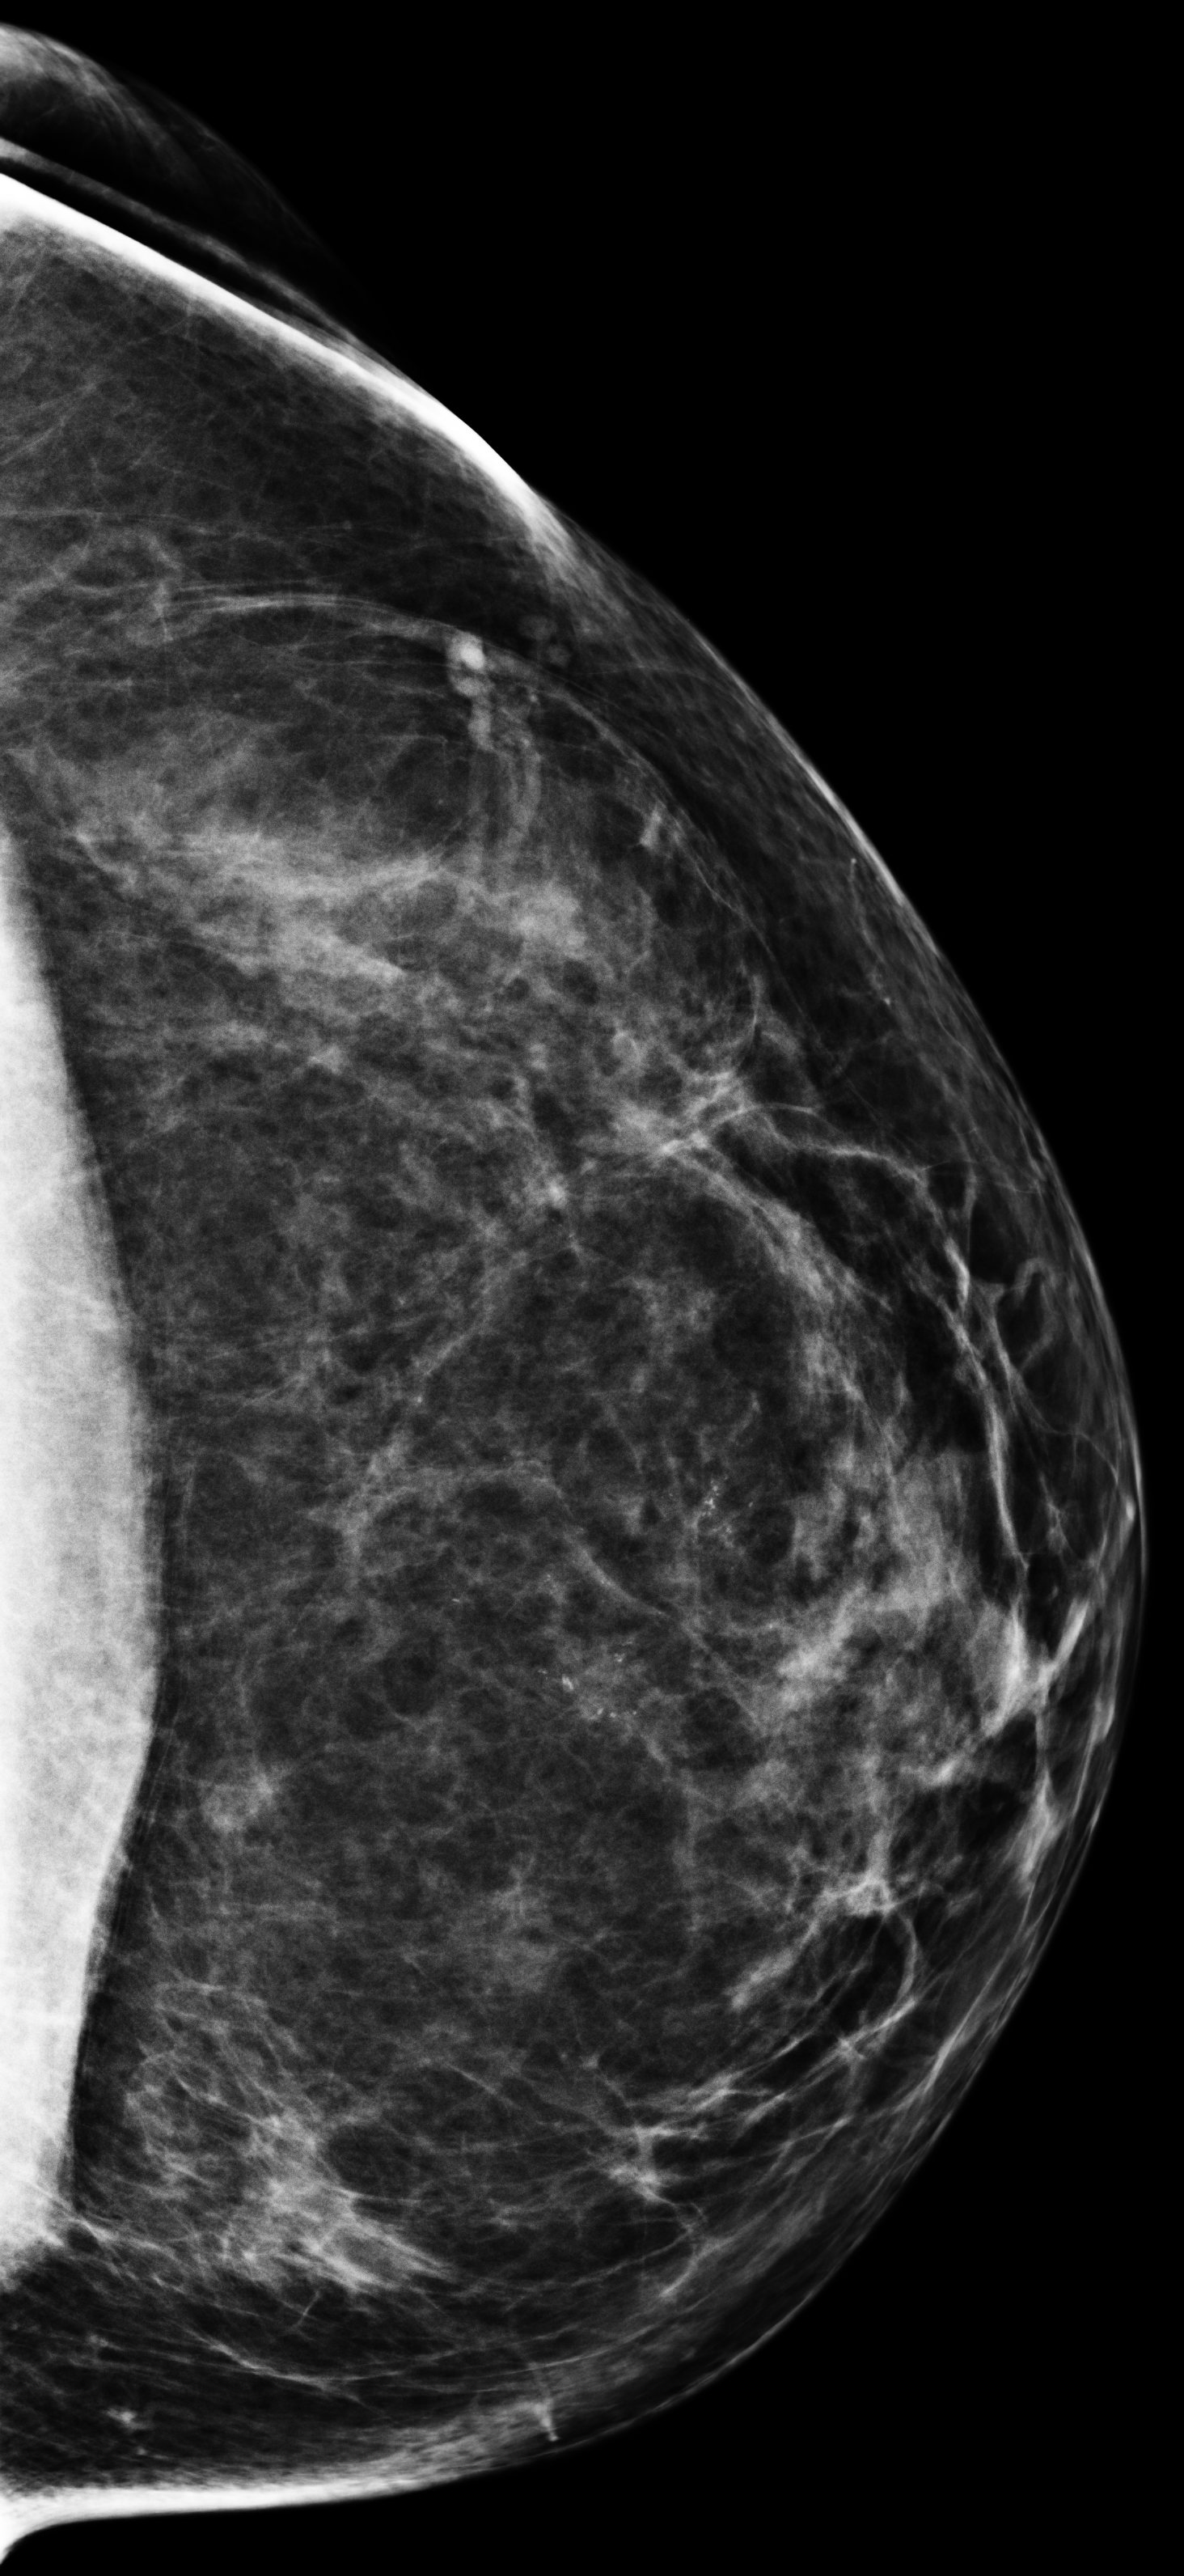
Mammogram of the left breast, craniocaudal view.
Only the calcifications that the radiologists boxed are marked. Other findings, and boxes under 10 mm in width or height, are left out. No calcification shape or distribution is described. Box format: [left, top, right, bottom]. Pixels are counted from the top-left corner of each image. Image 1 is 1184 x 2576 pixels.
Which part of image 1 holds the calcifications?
In image 1, one box marks microcalcifications, at [456, 1421, 911, 1762].
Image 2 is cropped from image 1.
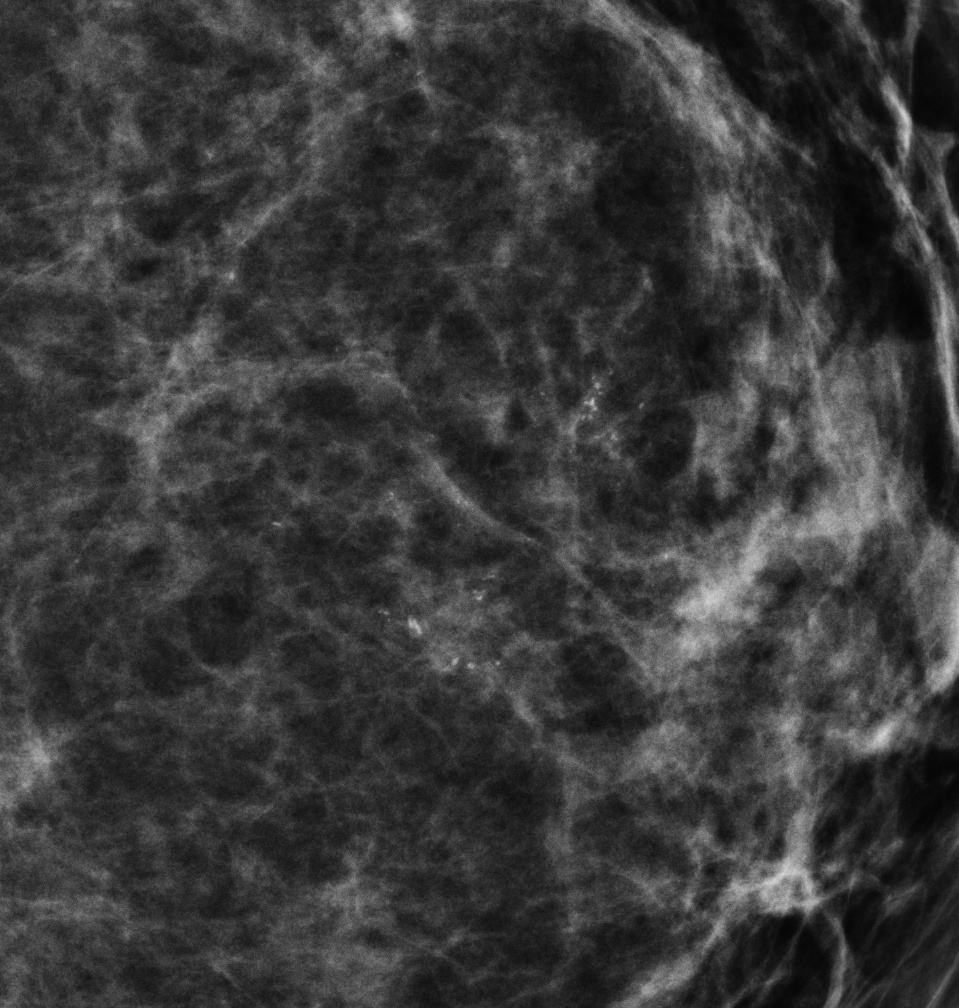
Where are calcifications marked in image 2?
The marked calcifications lie within [277, 302, 840, 724] in image 2.